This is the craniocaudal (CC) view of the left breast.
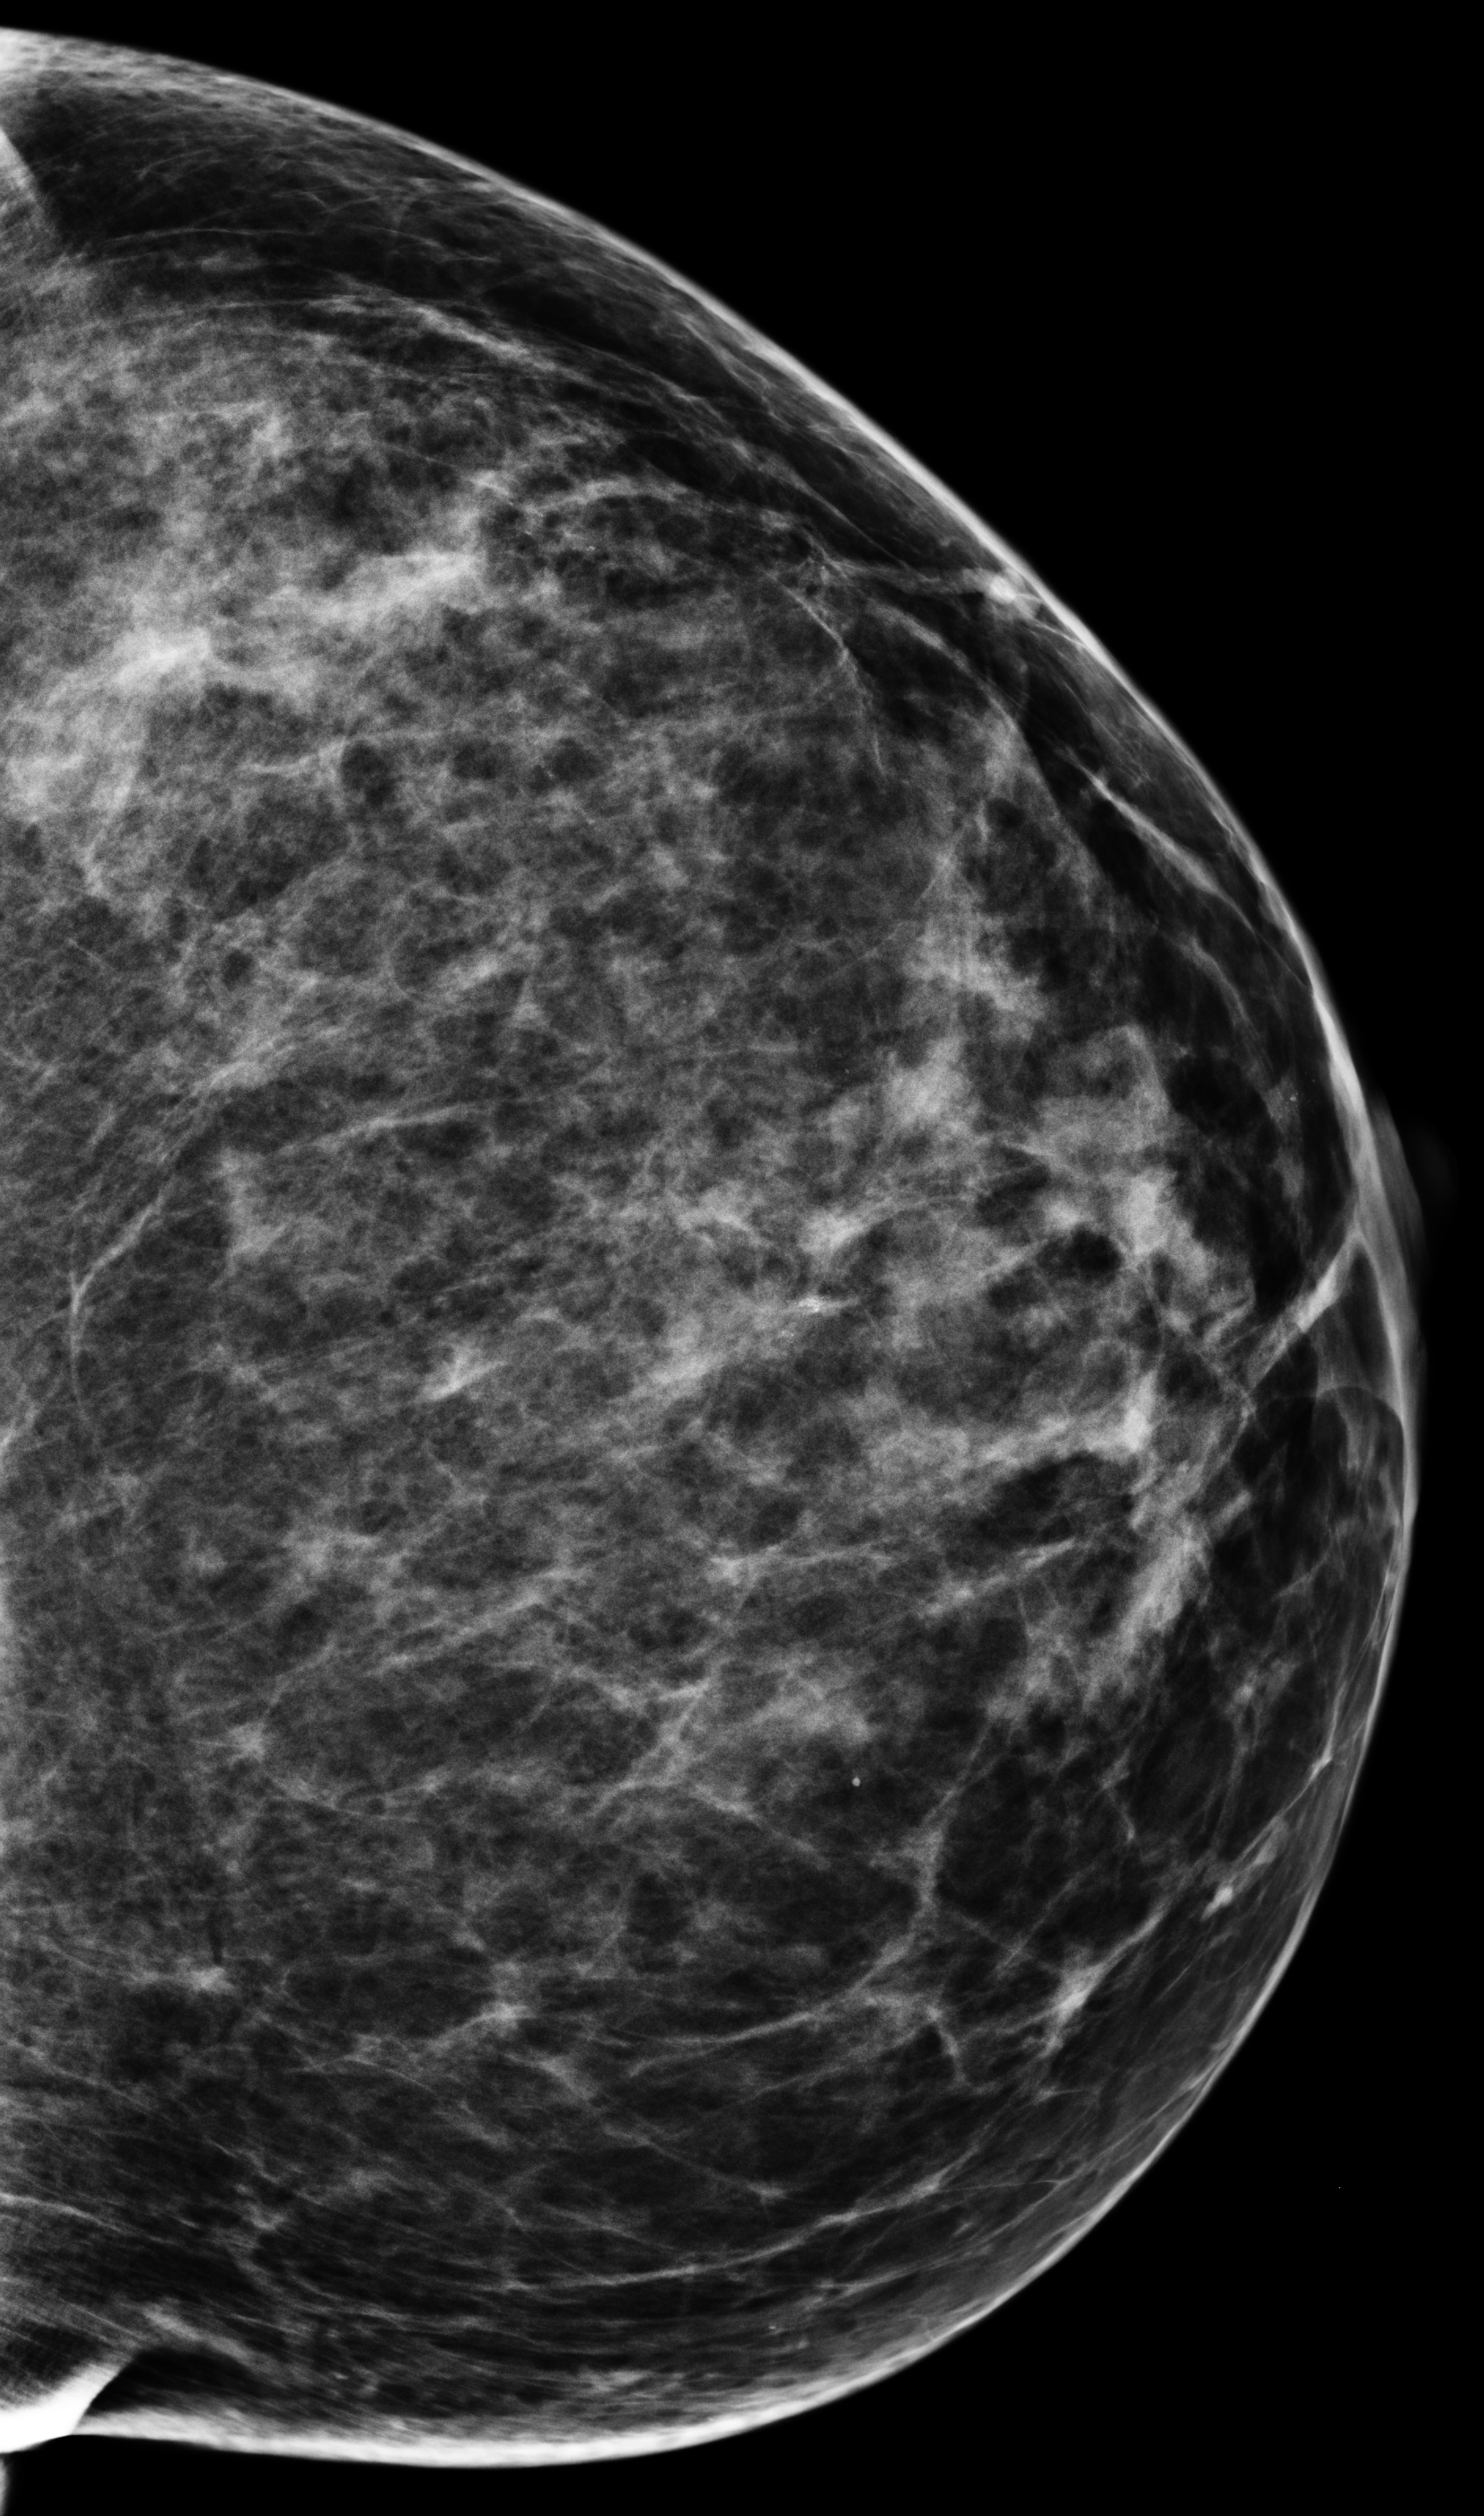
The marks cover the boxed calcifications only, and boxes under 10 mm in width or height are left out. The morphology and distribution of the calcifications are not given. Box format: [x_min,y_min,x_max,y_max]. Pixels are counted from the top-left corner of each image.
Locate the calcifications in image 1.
In image 1, two boxes mark microcalcifications, at [439,436,688,663] and [717,1189,937,1393].
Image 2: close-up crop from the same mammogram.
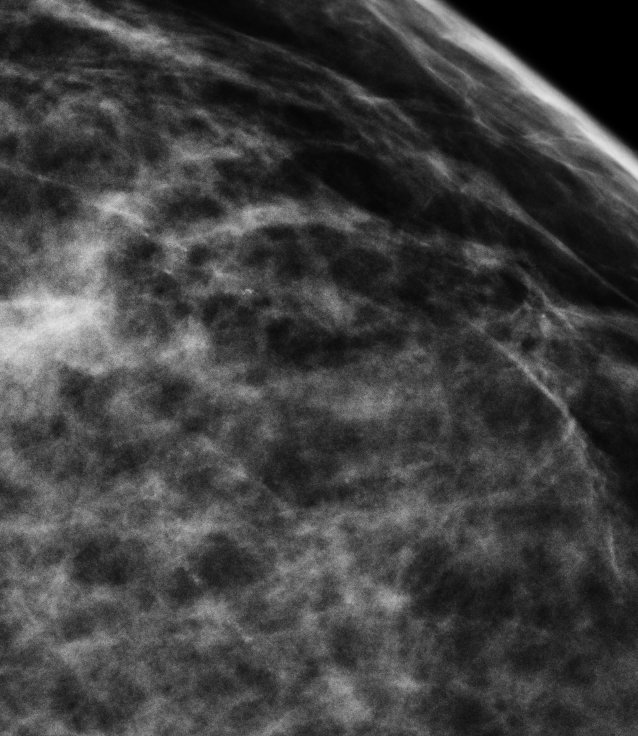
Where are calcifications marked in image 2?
In image 2, the box around the marked calcifications lies at [54,148,371,437].
Image 2 contains the first of the boxes listed for image 1.
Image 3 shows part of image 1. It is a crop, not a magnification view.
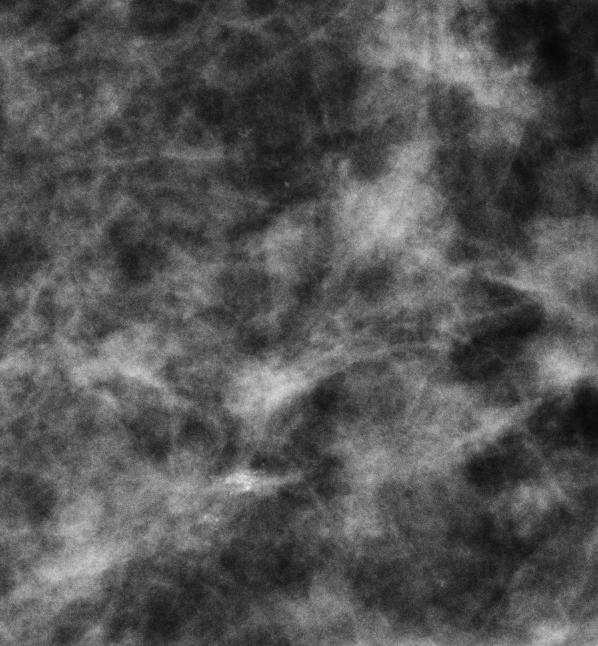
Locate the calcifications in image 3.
Within this crop (image 3) the box around the marked calcifications lies at [121,334,401,594].
Image 3 contains the second of the boxes listed for image 1.